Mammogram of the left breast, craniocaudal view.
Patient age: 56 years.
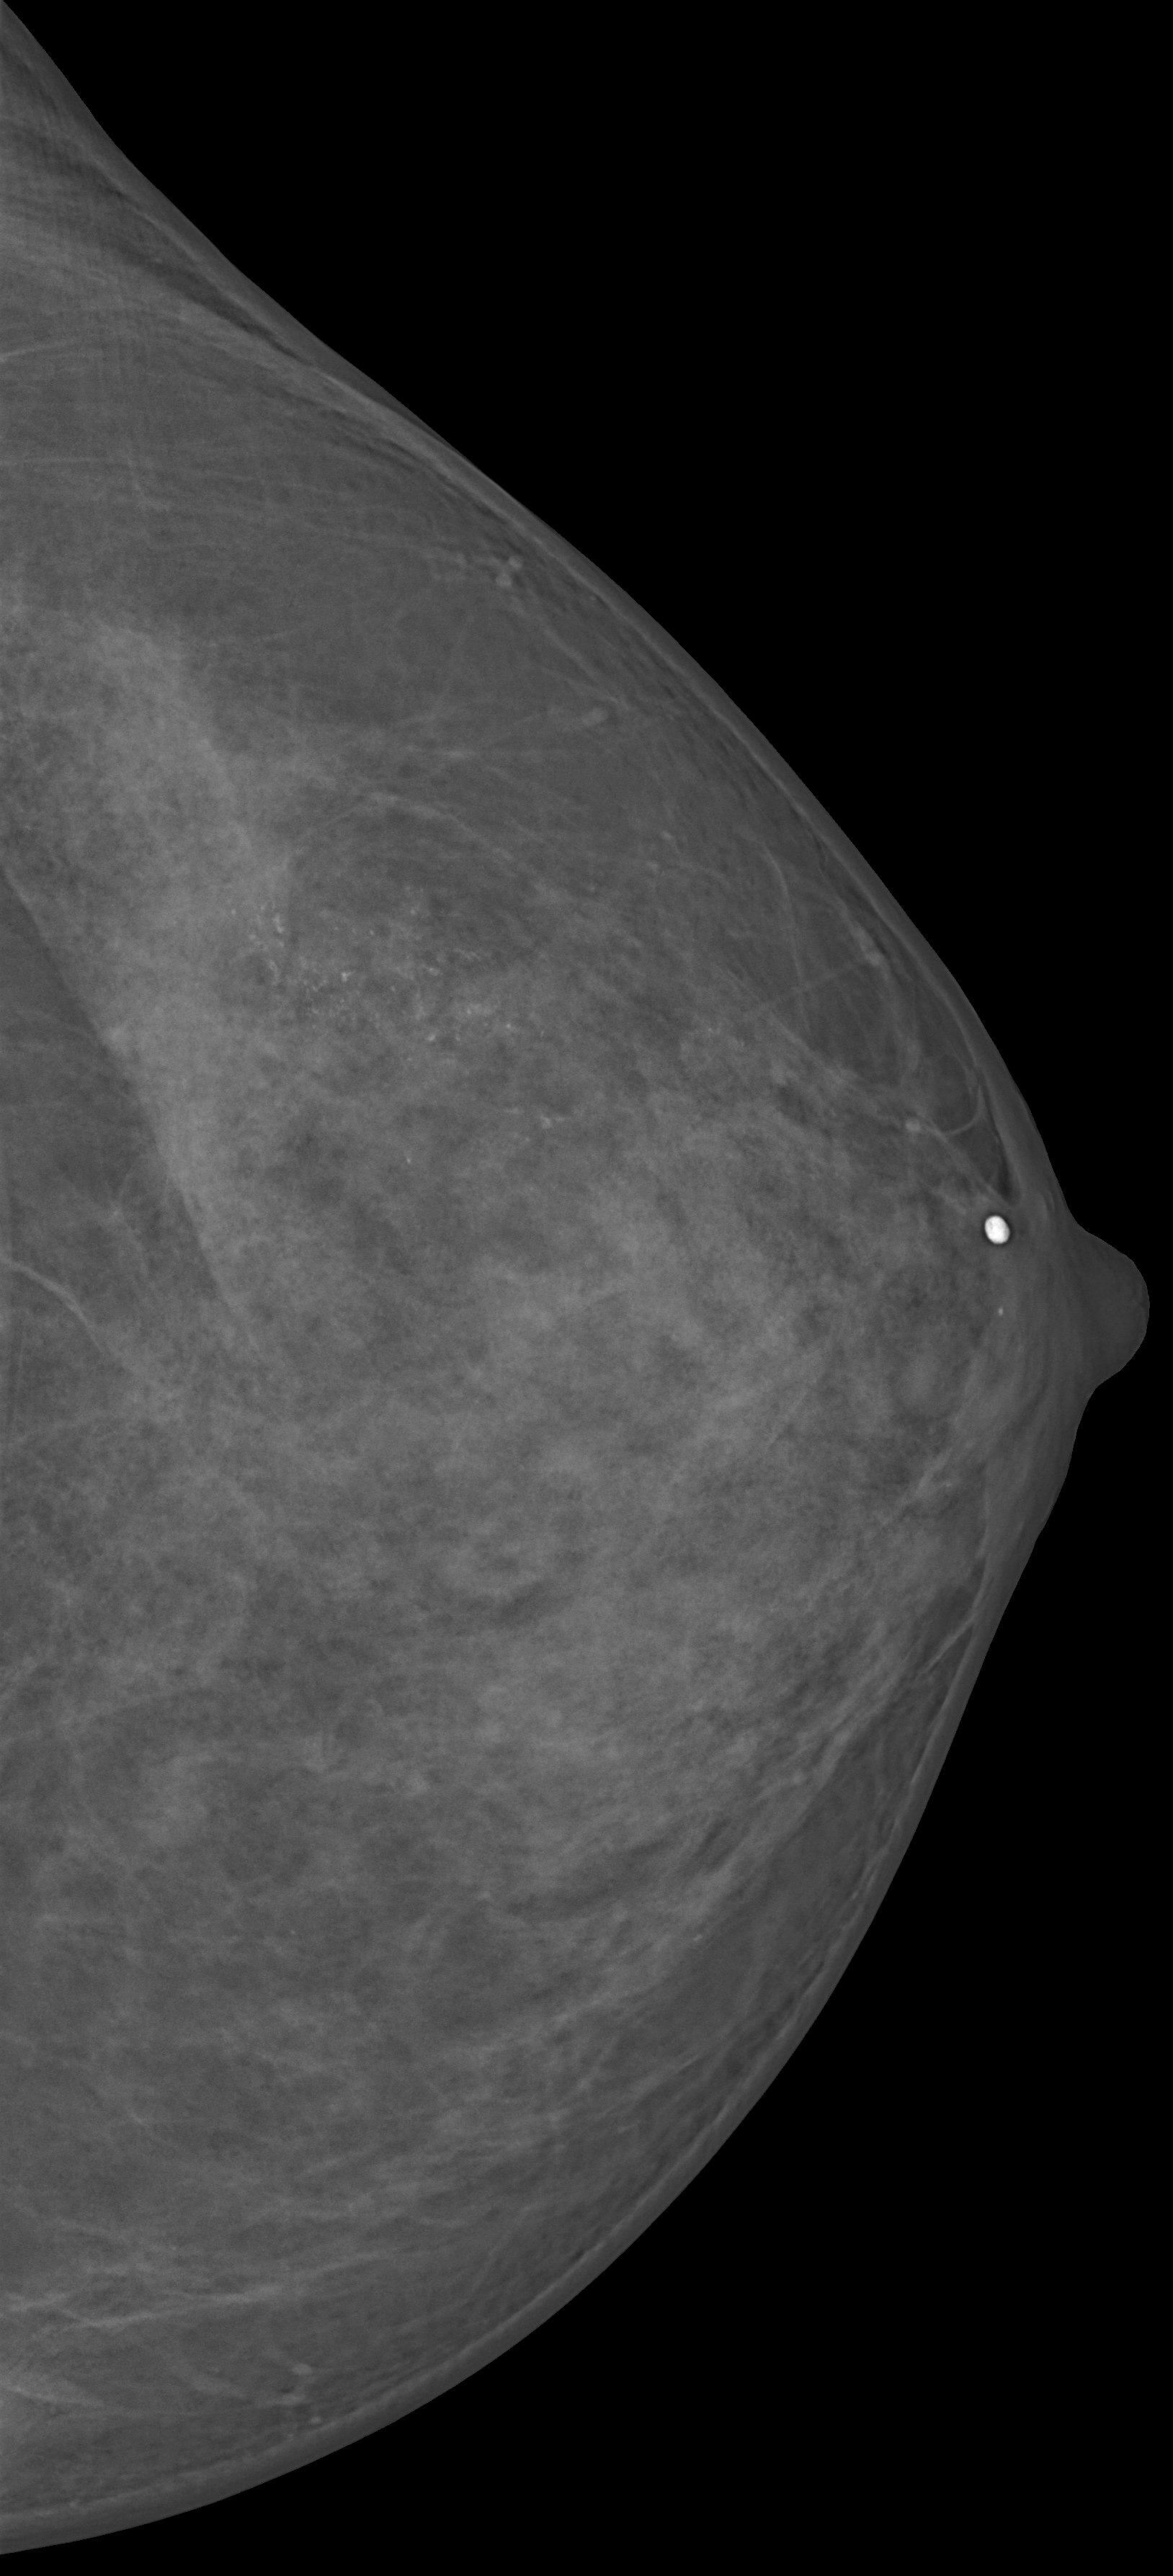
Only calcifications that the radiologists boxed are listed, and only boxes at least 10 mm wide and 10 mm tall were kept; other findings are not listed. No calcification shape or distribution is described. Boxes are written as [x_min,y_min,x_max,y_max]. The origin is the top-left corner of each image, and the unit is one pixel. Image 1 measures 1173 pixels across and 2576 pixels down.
Microcalcifications are marked in image 1 (one box): [138,830,713,1162].
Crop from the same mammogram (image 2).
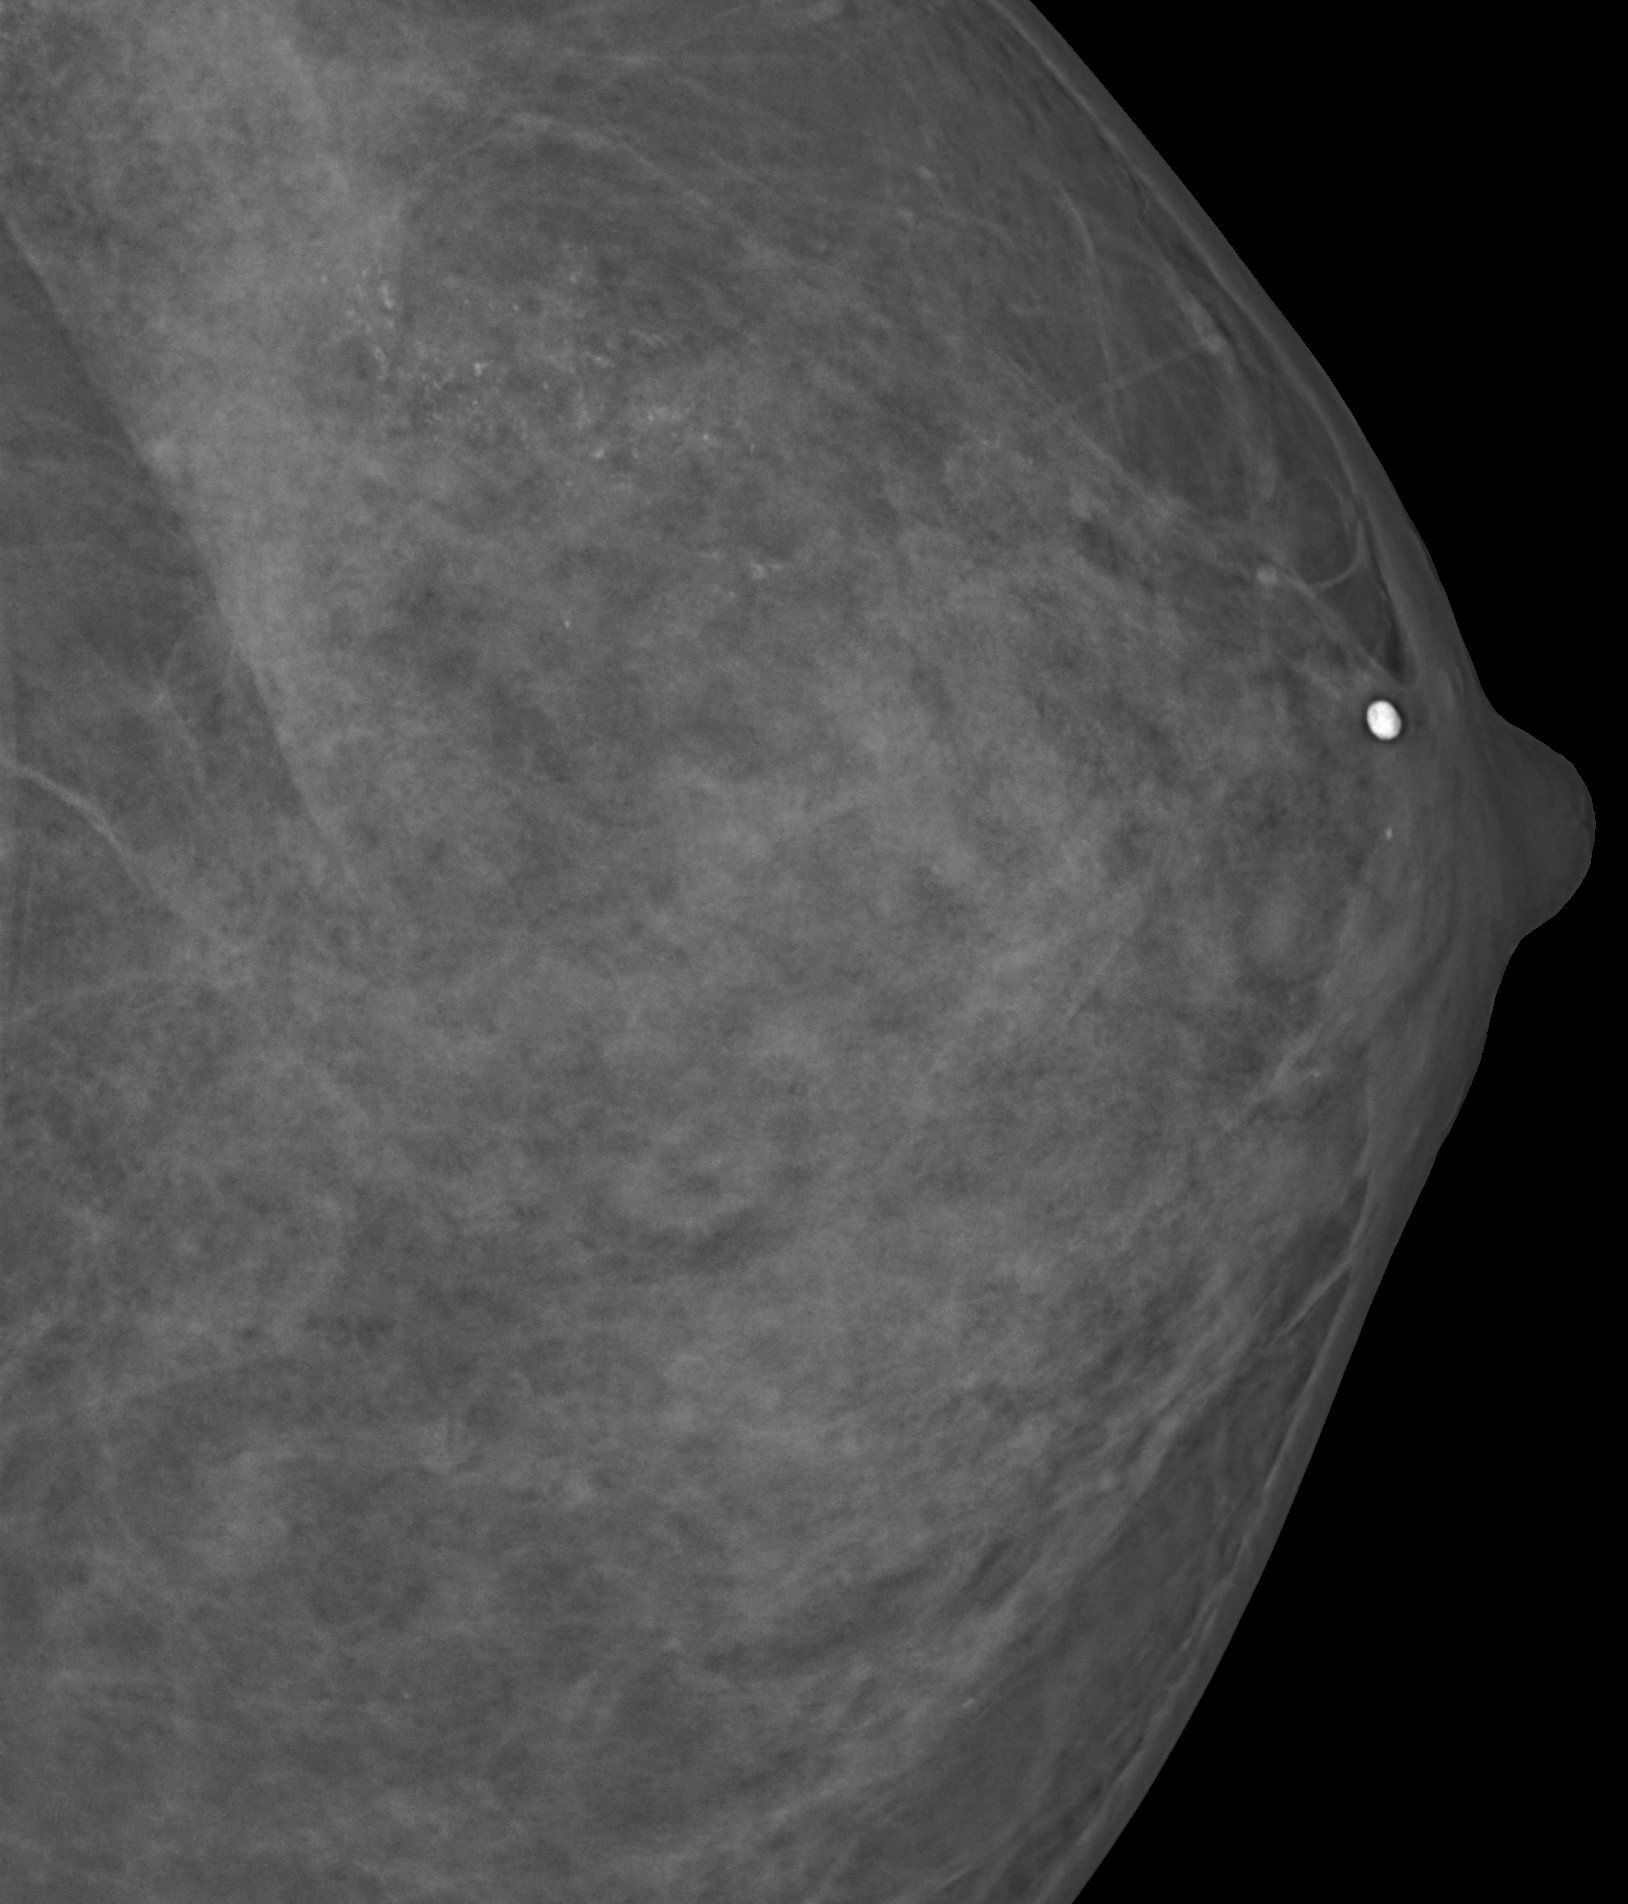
In image 2, the box around the marked calcifications lies at [192,165,989,626].